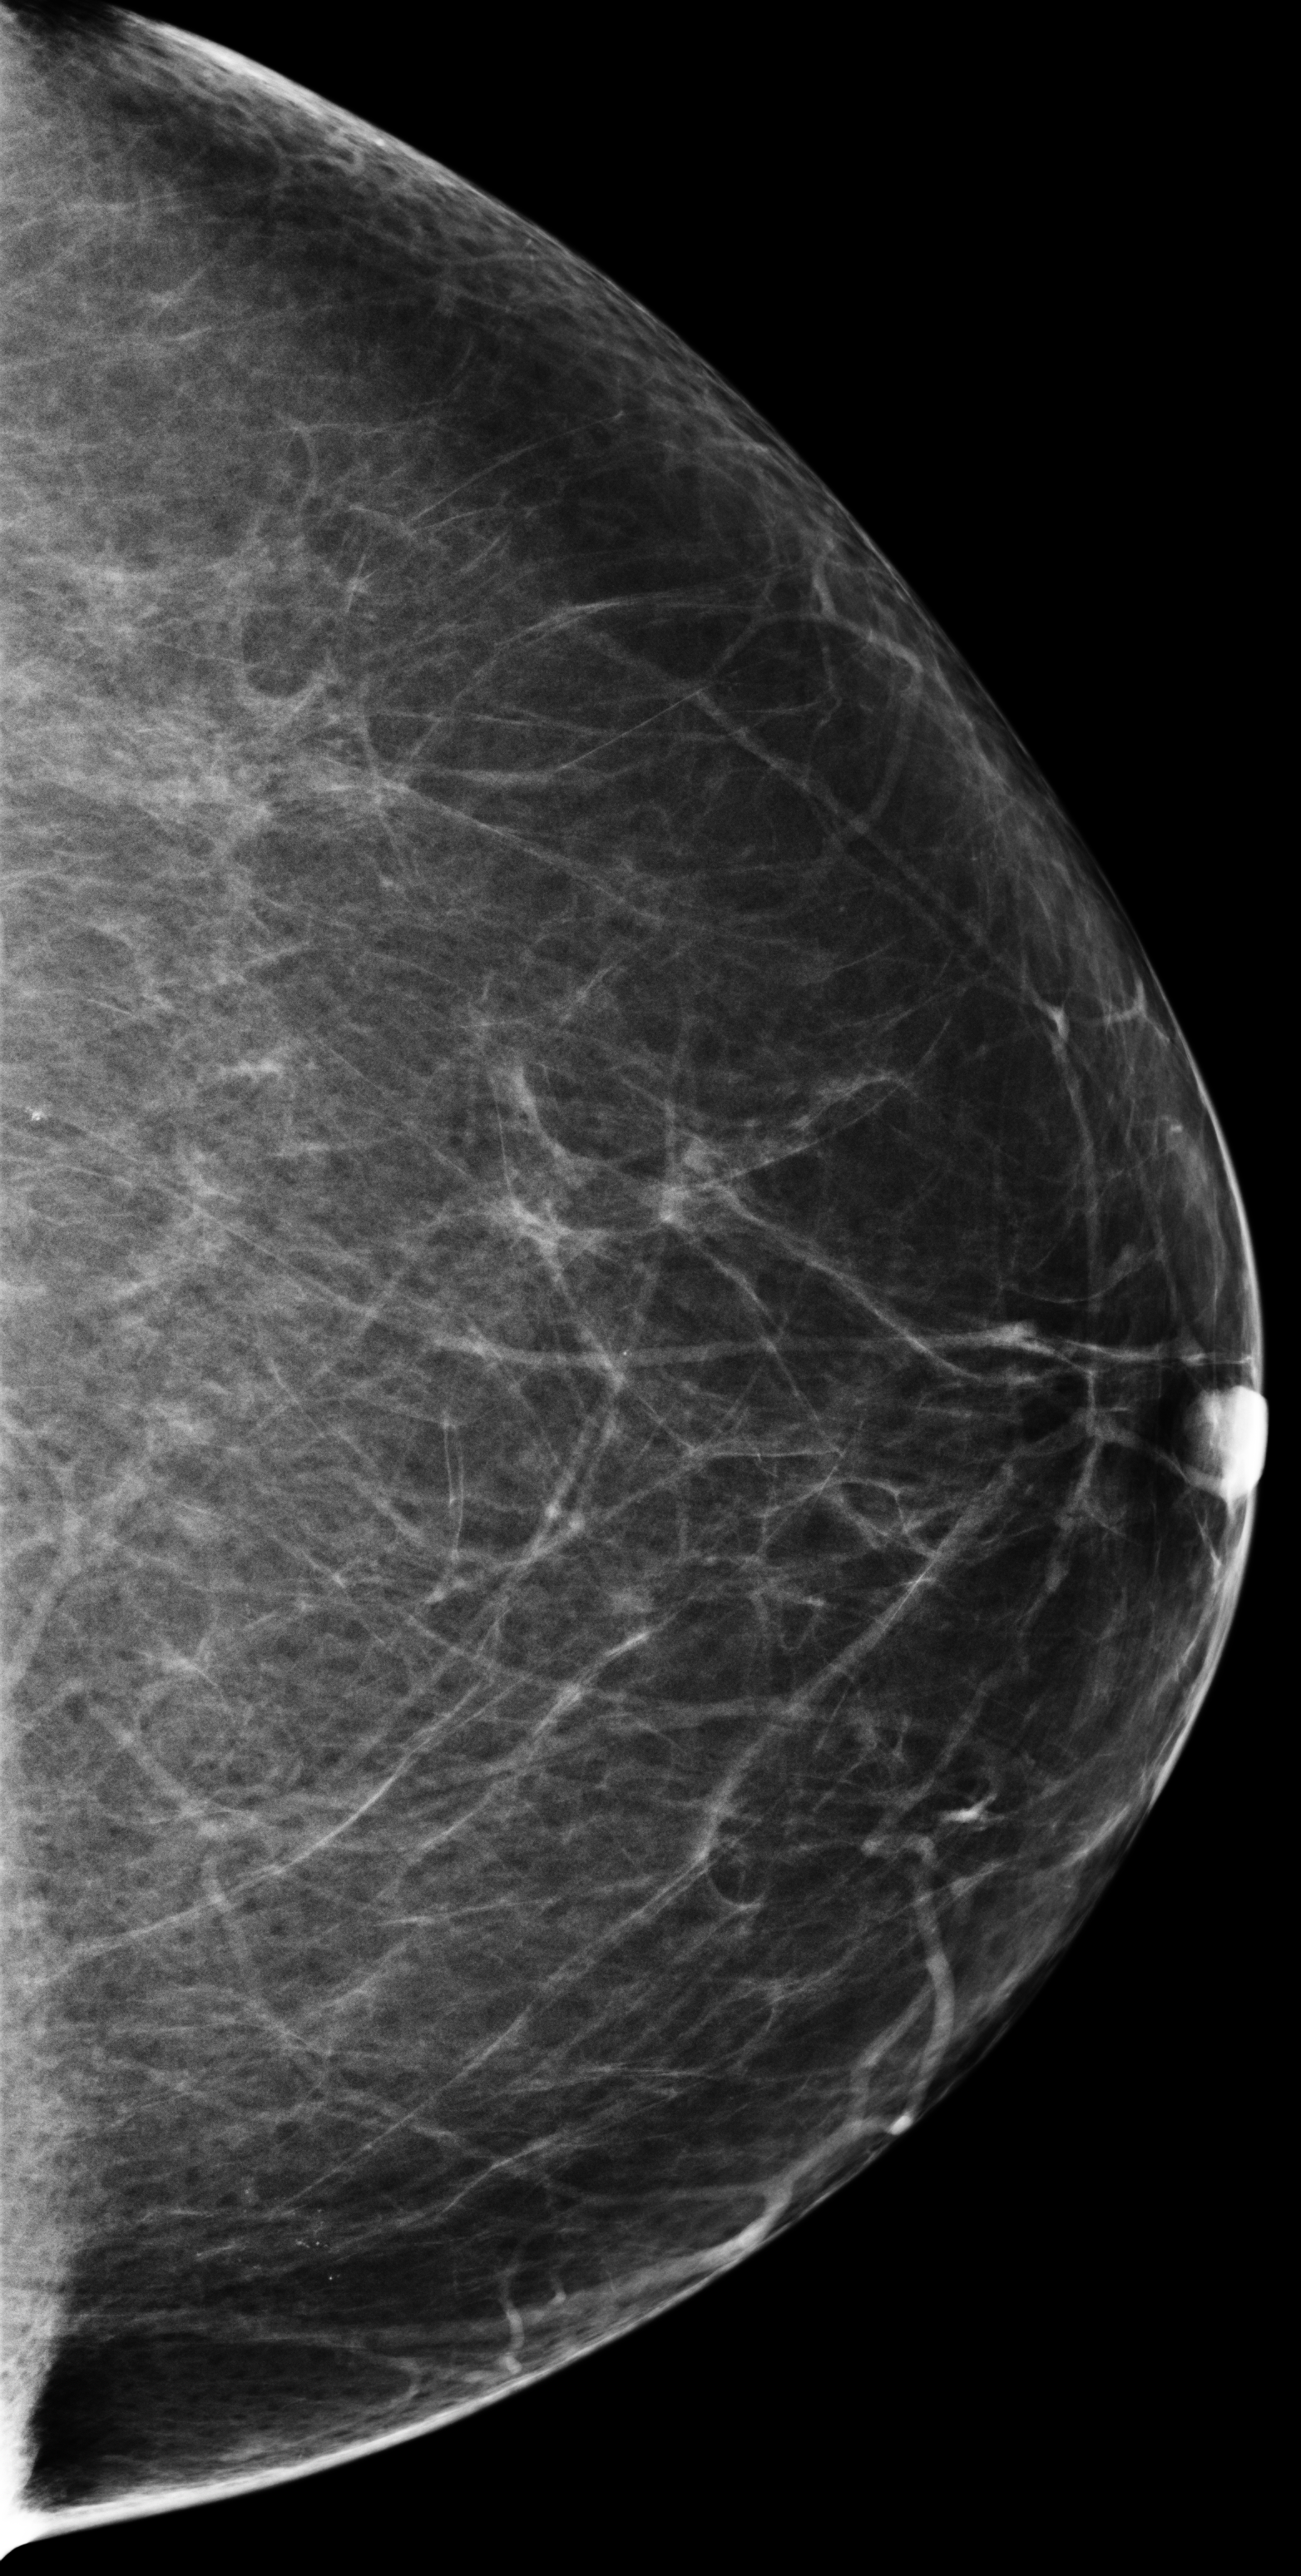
Examination: mammography. Left breast, CC view.
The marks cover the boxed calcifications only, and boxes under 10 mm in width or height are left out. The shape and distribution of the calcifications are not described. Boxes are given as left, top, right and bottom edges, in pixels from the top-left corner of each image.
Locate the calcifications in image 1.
In image 1, one box marks calcifications, at {"left": 159, "top": 2058, "right": 392, "bottom": 2315}.
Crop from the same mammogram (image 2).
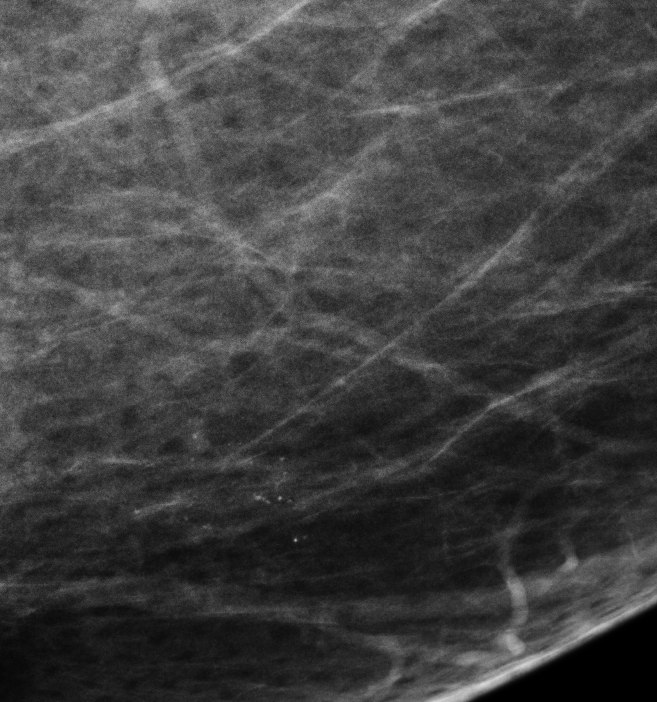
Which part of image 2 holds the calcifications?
In image 2, the box around the marked calcifications lies at {"left": 89, "top": 275, "right": 369, "bottom": 584}.